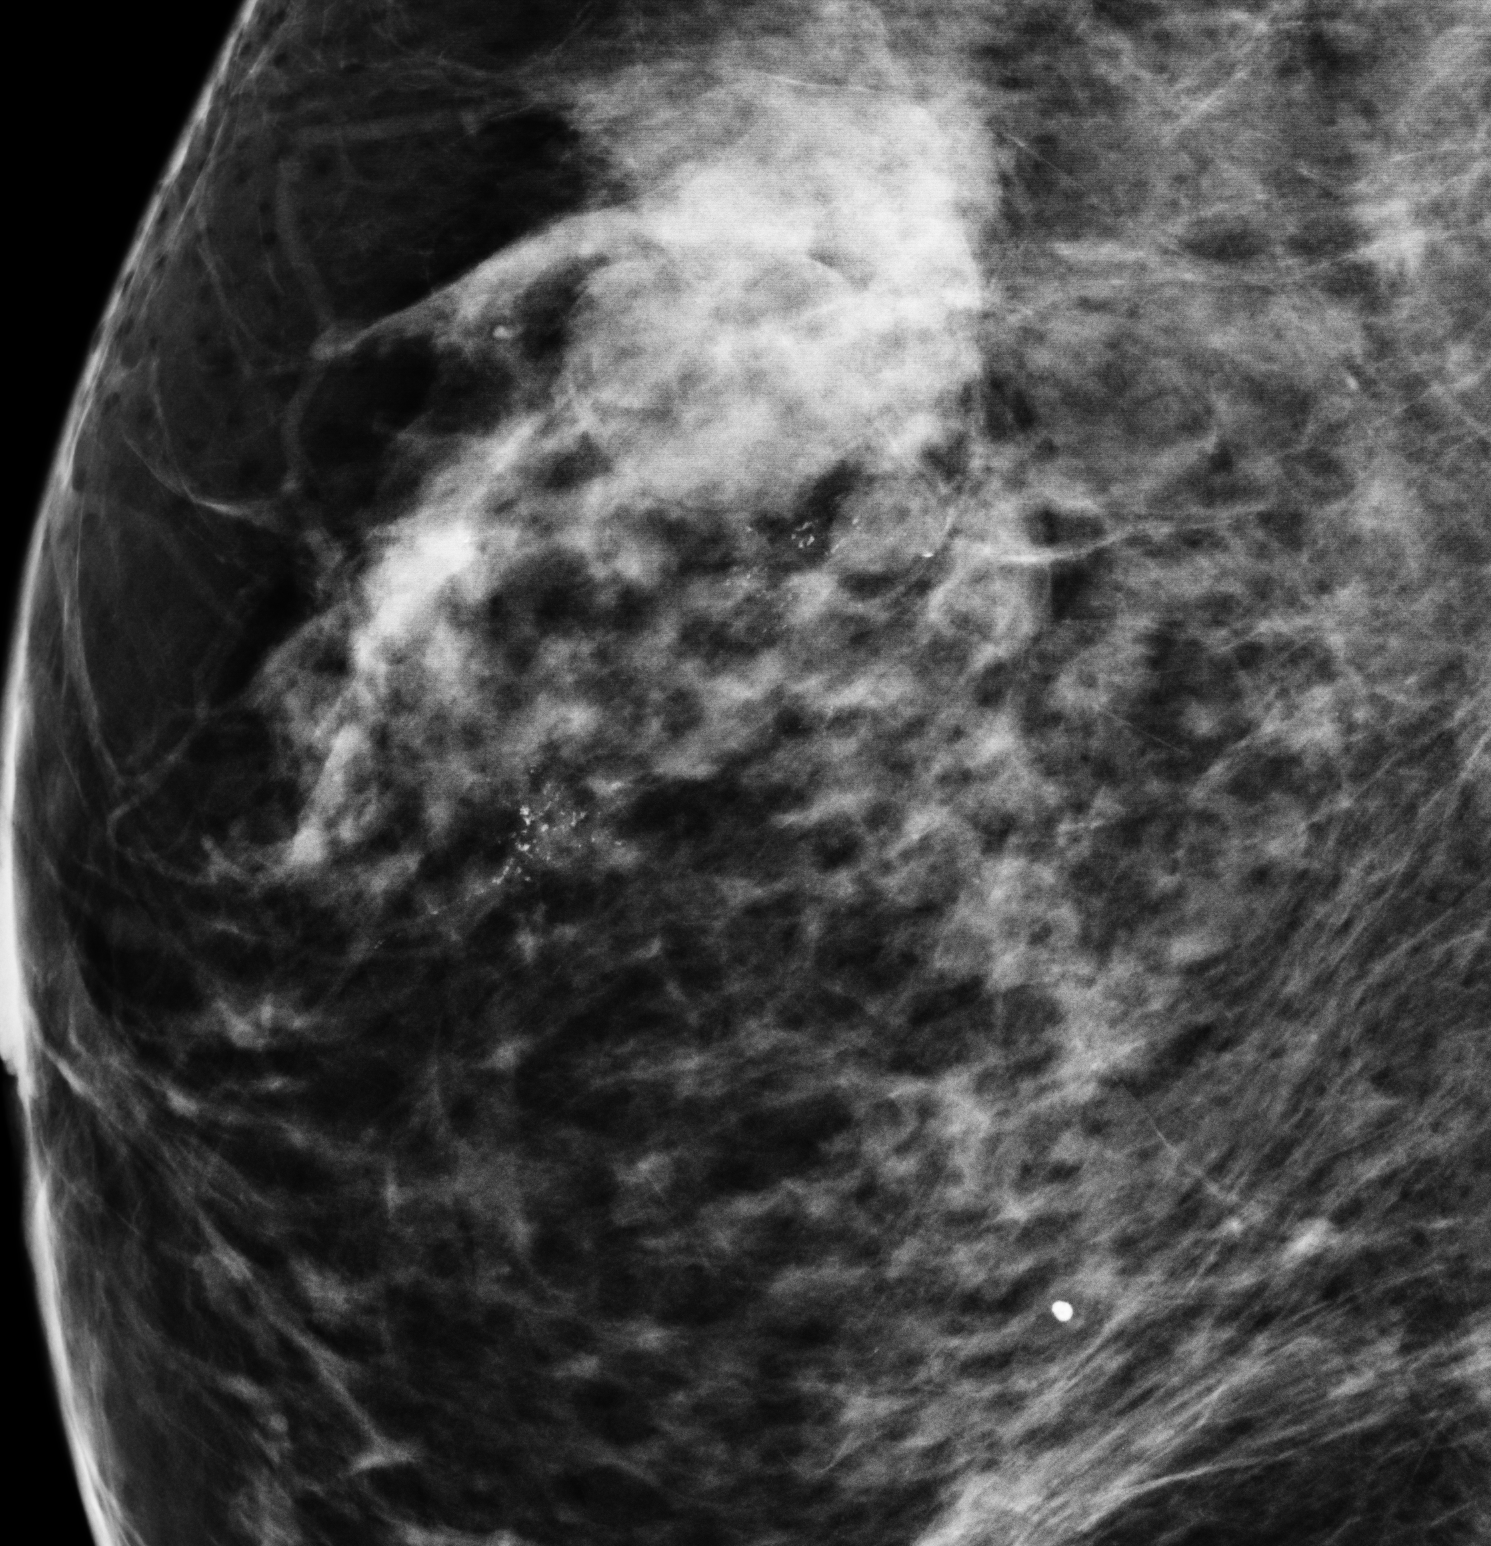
Cropped detail of a digital mammogram.
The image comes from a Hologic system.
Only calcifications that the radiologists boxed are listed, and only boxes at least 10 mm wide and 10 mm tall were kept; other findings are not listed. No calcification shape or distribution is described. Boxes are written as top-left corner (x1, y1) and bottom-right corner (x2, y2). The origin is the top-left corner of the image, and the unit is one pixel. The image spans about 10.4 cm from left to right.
{"finding": "calcifications", "boxes": [{"x1": 422, "y1": 718, "x2": 666, "y2": 940}, {"x1": 708, "y1": 458, "x2": 883, "y2": 700}], "box_sizes": ["17 x 16 mm", "12 x 17 mm"]}